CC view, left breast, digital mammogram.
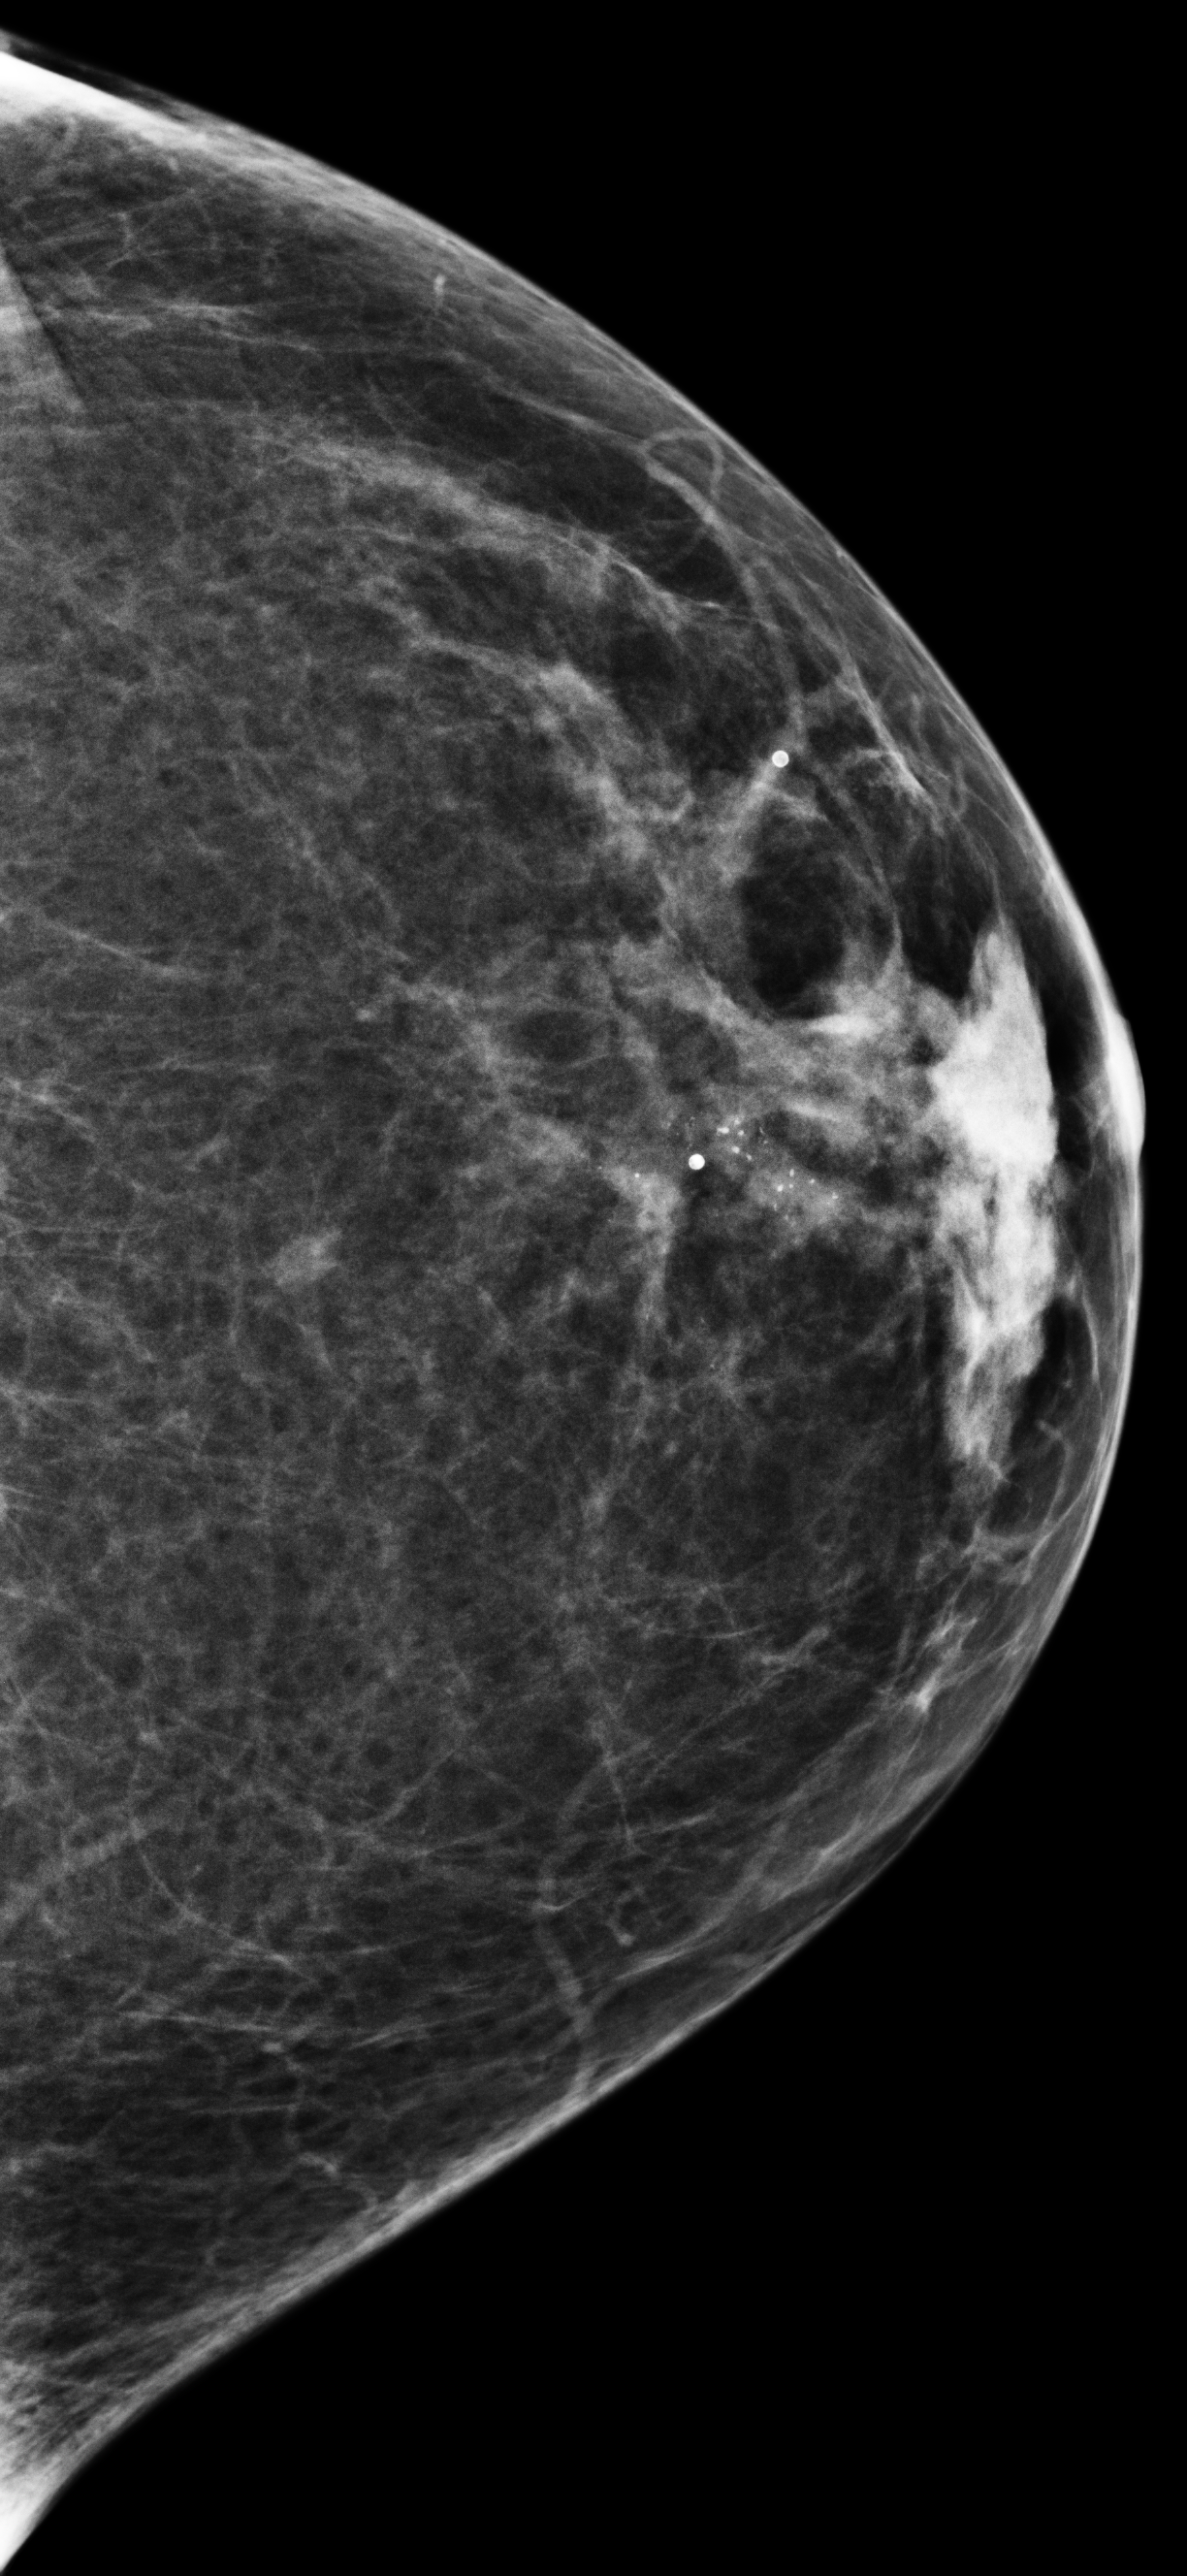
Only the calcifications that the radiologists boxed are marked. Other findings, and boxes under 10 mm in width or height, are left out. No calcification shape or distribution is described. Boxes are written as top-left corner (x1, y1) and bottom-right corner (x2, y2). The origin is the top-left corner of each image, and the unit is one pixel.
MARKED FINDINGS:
The radiologists marked calcifications in image 1: (x1=609, y1=1044, x2=898, y2=1266).
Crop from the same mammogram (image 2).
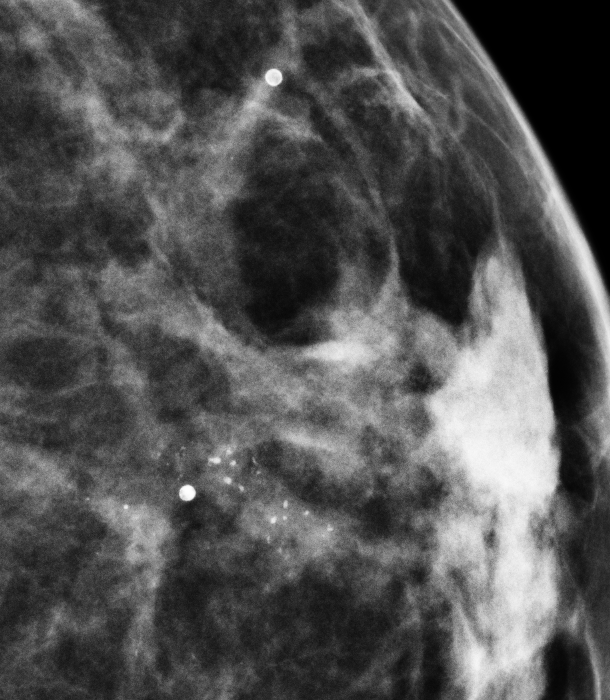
In image 2, the box around the marked calcifications lies at (x1=97, y1=371, x2=395, y2=600).